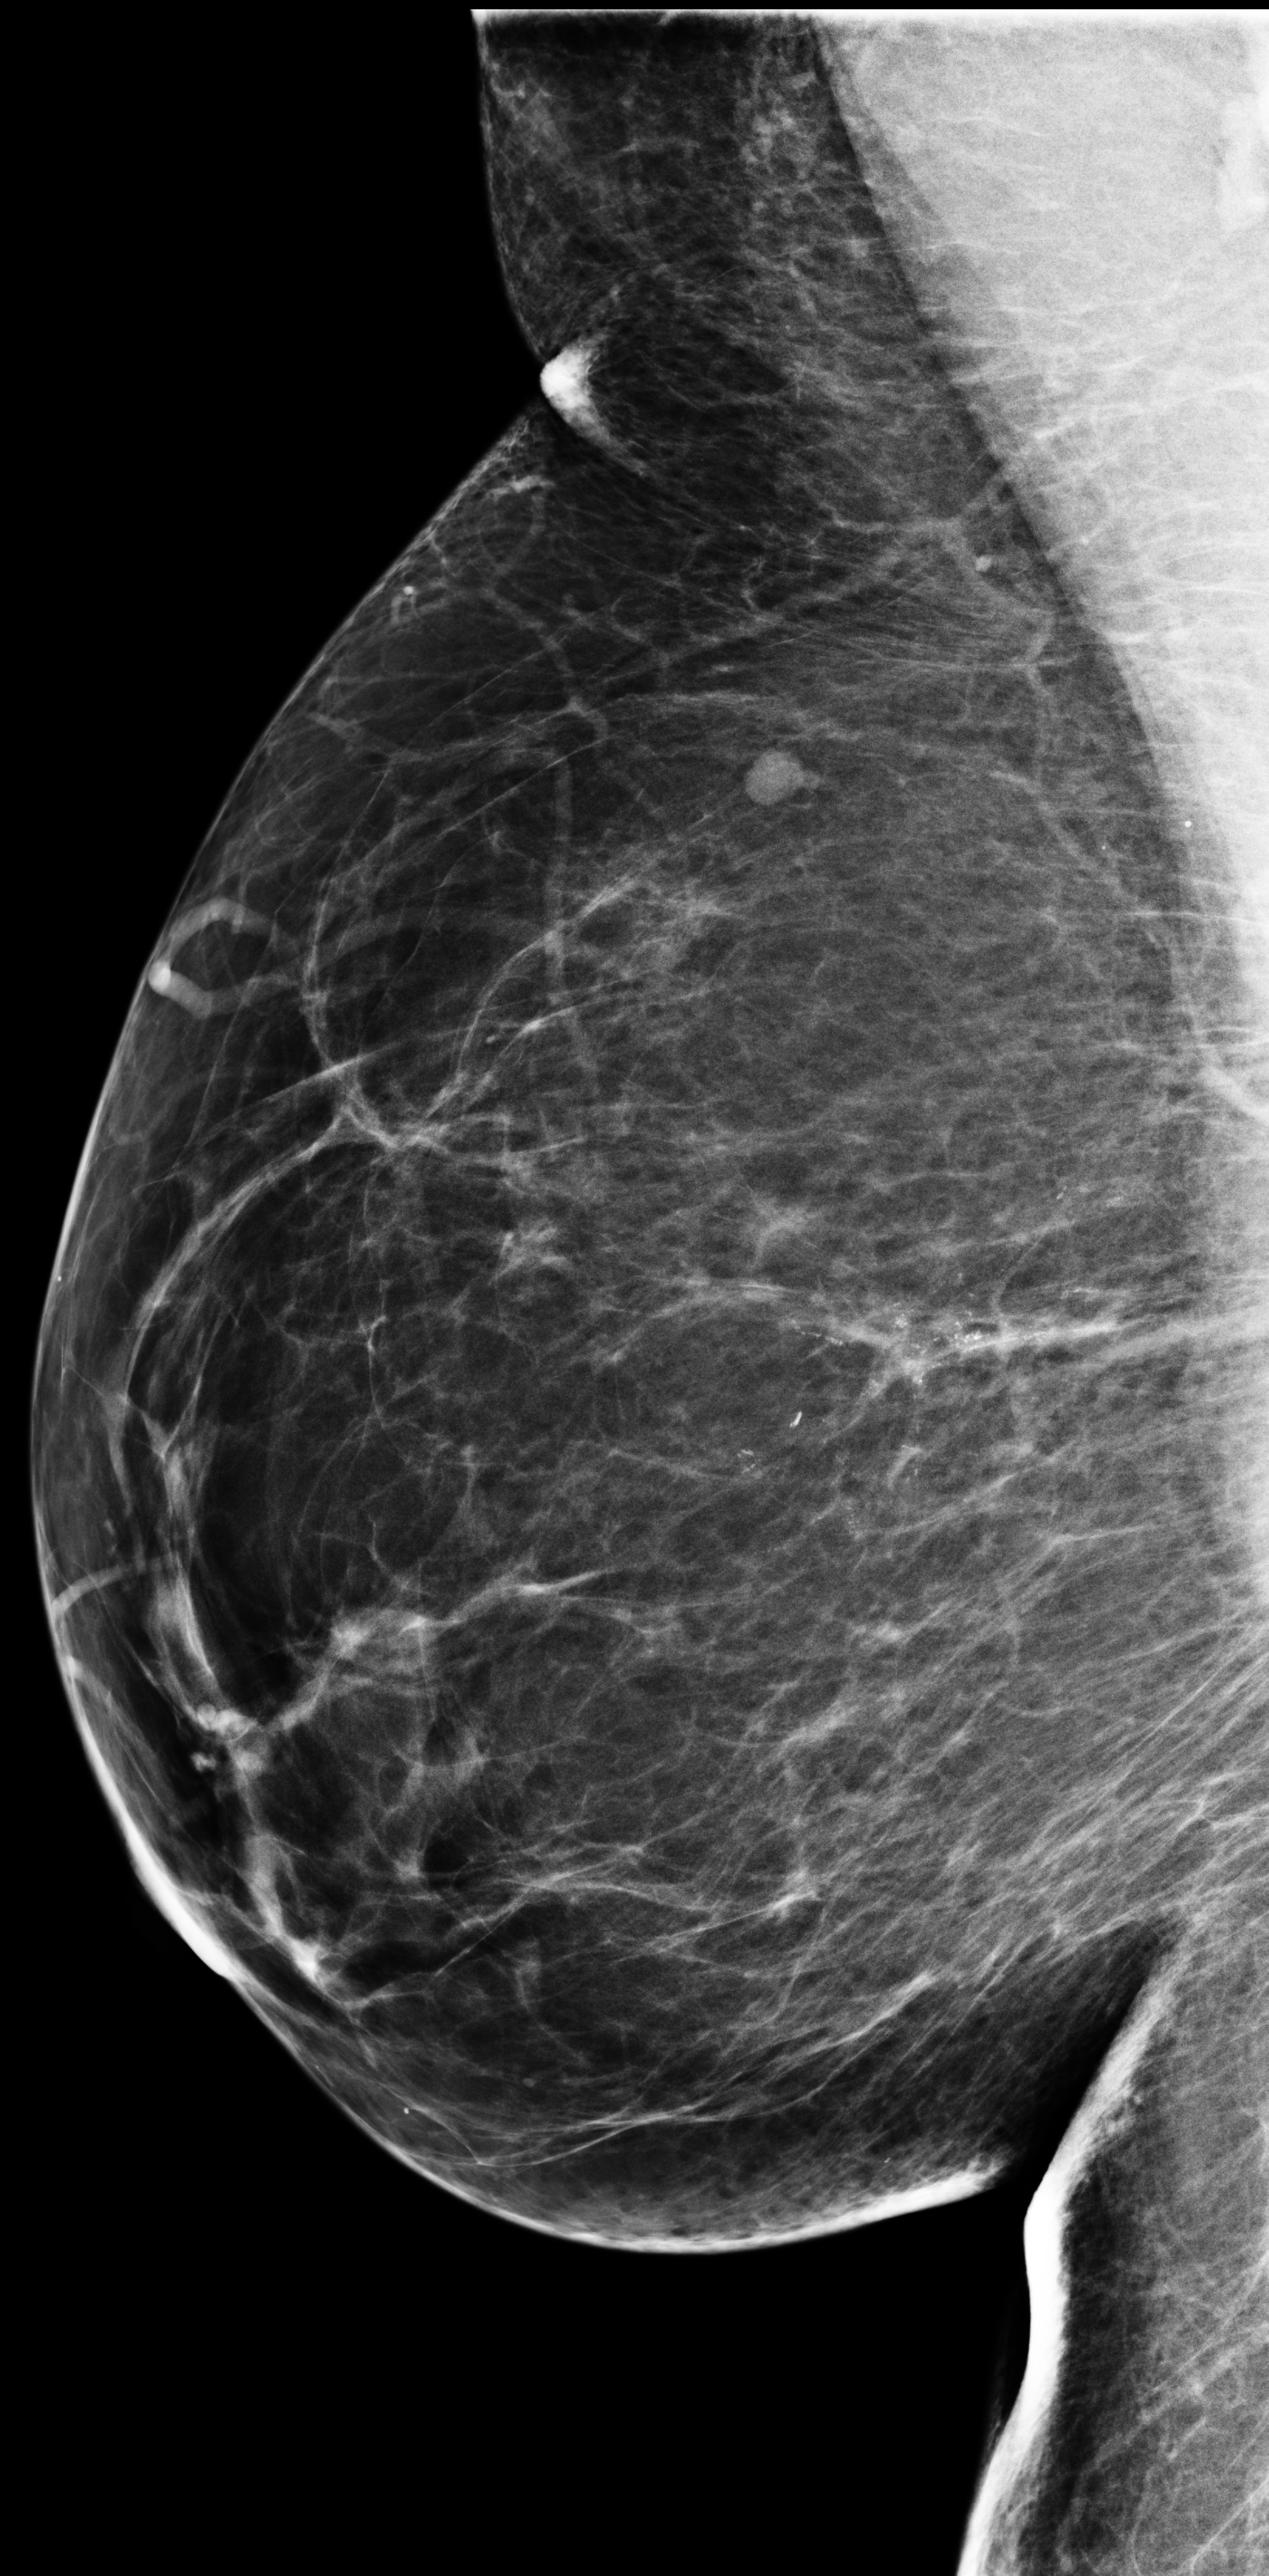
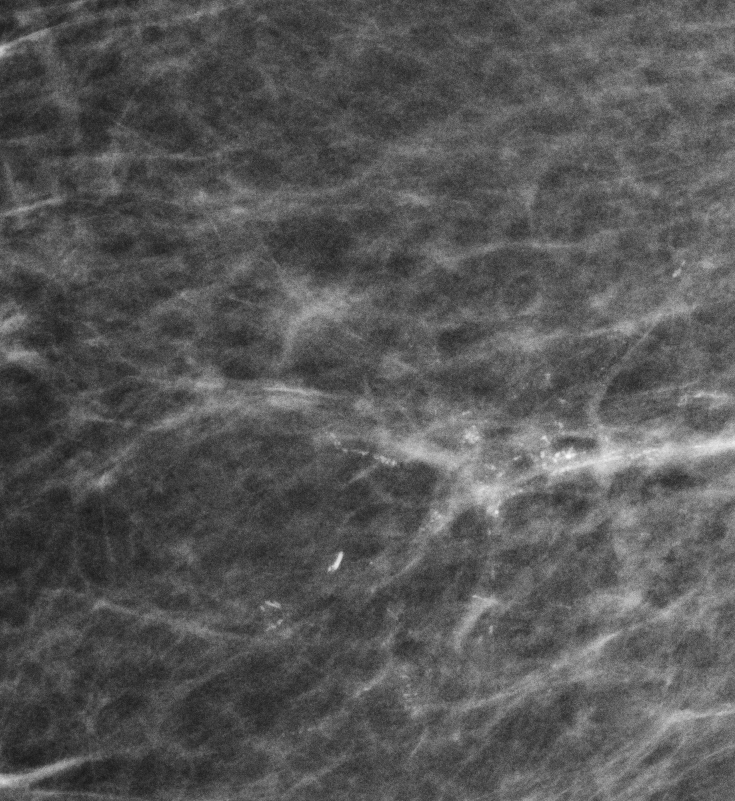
Mammogram of the right breast, MLO view.
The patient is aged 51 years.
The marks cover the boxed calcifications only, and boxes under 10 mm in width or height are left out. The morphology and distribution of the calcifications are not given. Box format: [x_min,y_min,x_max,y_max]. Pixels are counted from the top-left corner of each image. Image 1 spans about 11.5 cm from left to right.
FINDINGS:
The radiologists marked microcalcifications in image 1: [738,1202,1077,1479].
Size of the box: about 31 x 25 mm (width x height).
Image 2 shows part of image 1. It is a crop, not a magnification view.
In image 2, the box around the marked calcifications lies at [261,281,699,639].